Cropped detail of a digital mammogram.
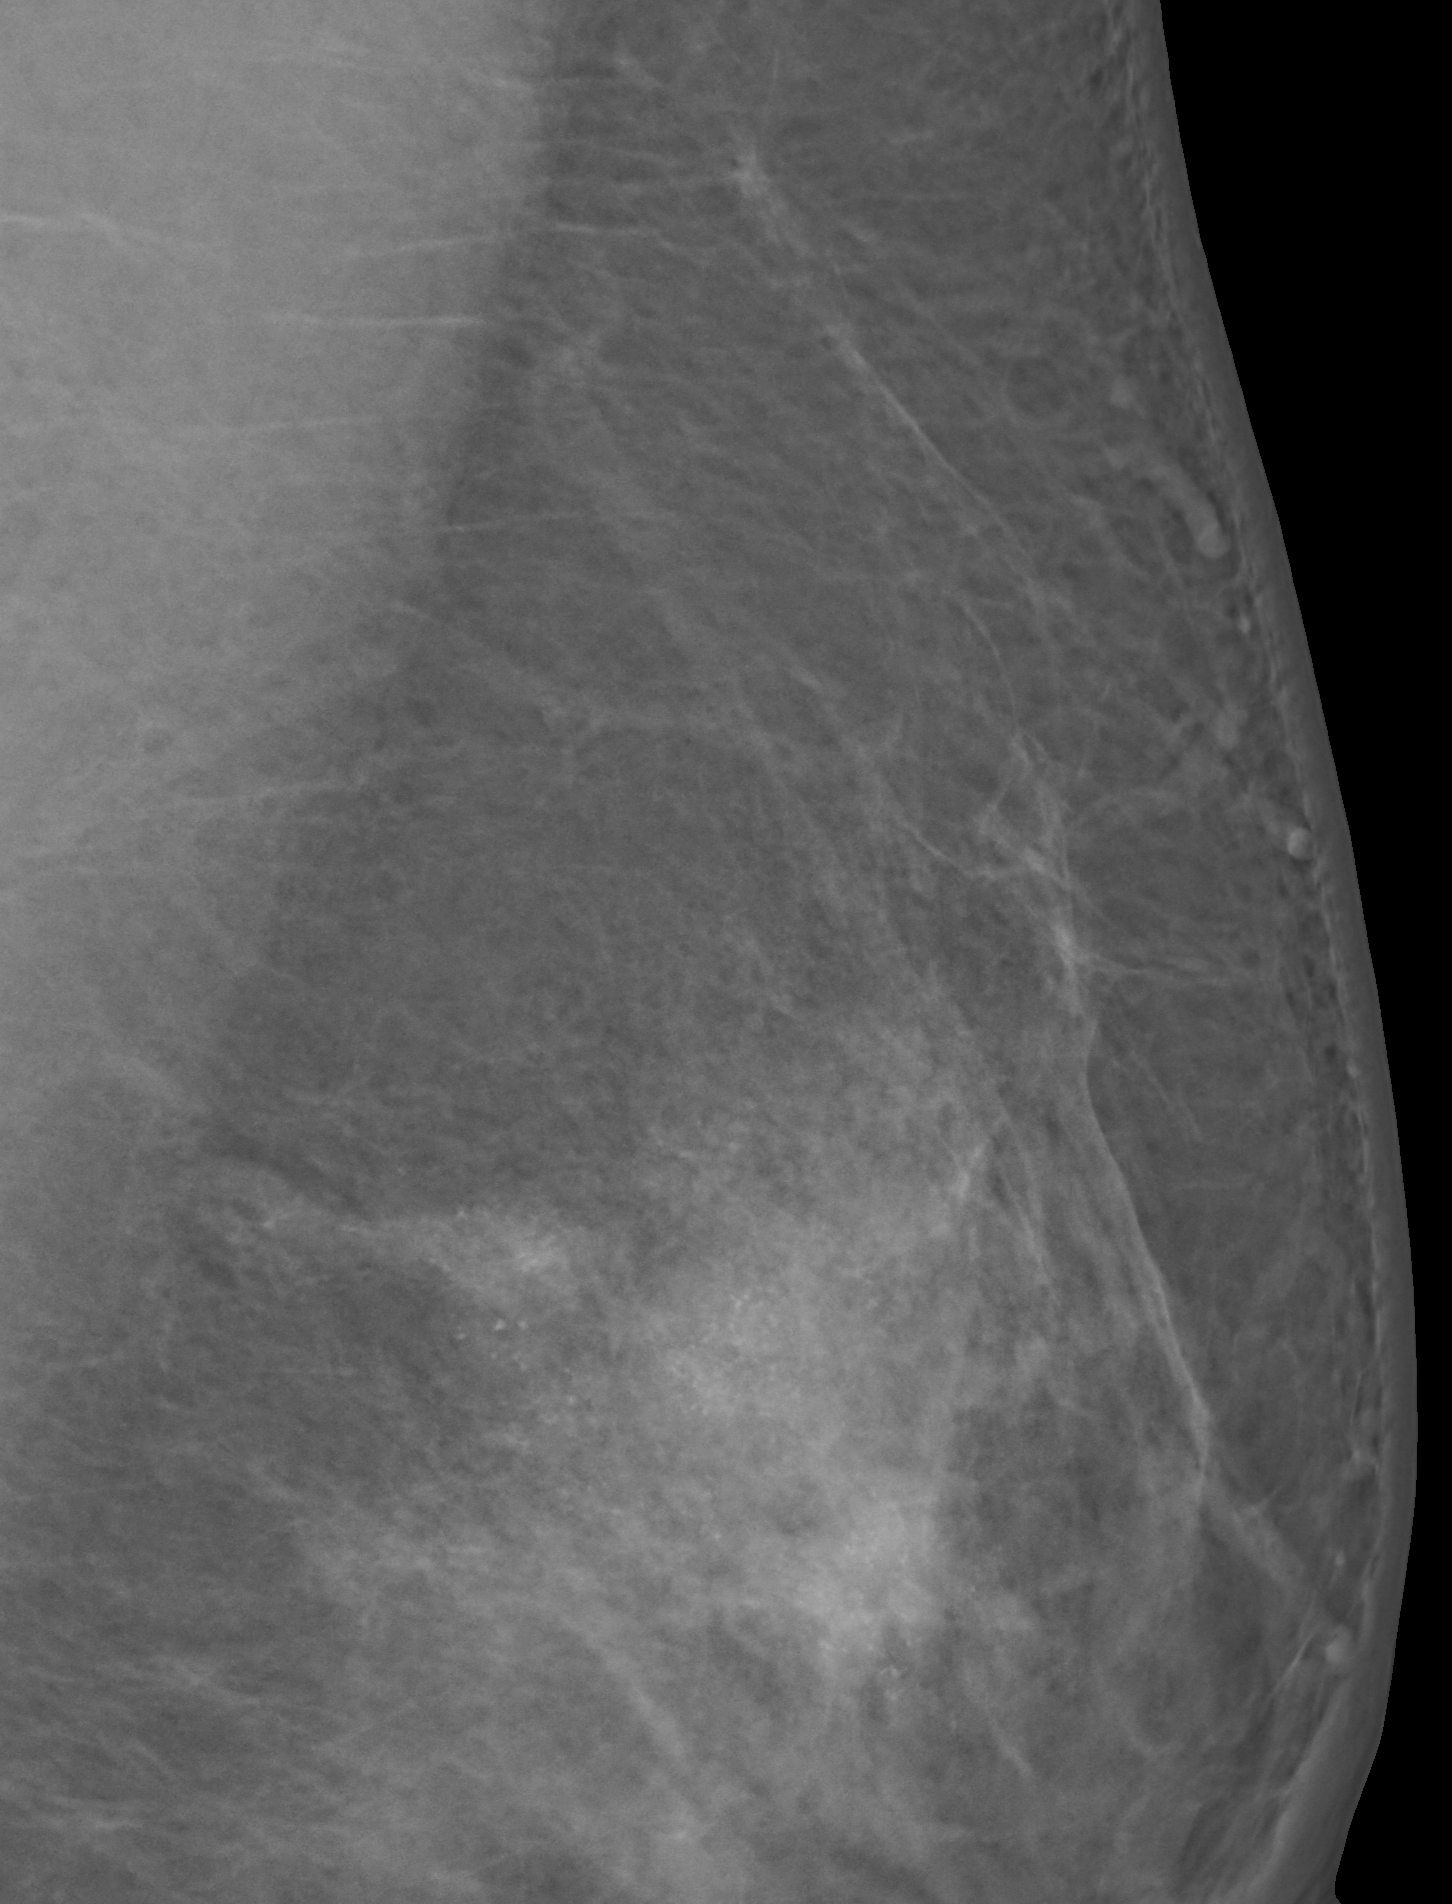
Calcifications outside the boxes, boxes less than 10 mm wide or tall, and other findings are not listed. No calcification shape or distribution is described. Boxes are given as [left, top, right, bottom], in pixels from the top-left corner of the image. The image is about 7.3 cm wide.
In the image, one box marks calcifications, at [230, 1147, 1044, 1727].
Size of the box: about 41 x 29 mm (width x height).